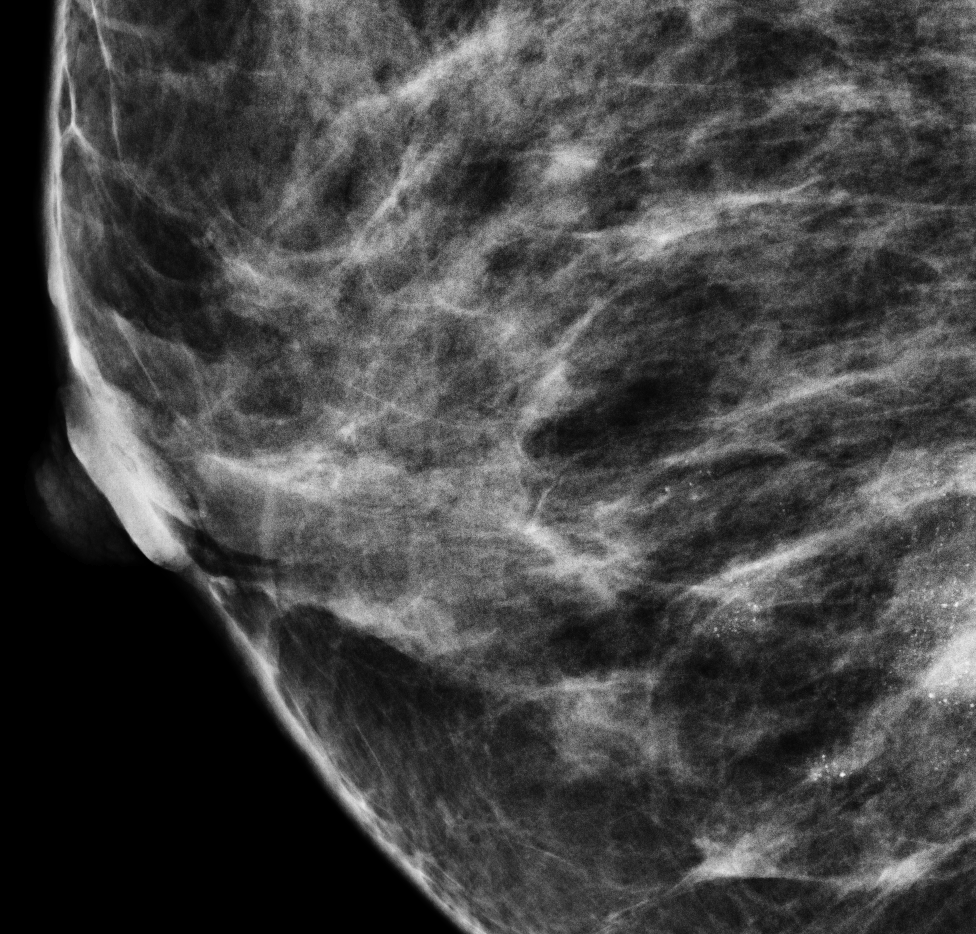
Close-up crop from a mammogram.
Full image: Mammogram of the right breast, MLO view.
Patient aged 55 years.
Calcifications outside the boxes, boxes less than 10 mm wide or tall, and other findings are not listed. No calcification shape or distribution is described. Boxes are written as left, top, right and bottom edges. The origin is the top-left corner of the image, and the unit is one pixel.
Marked calcifications: (left=647, top=449, right=973, bottom=847)